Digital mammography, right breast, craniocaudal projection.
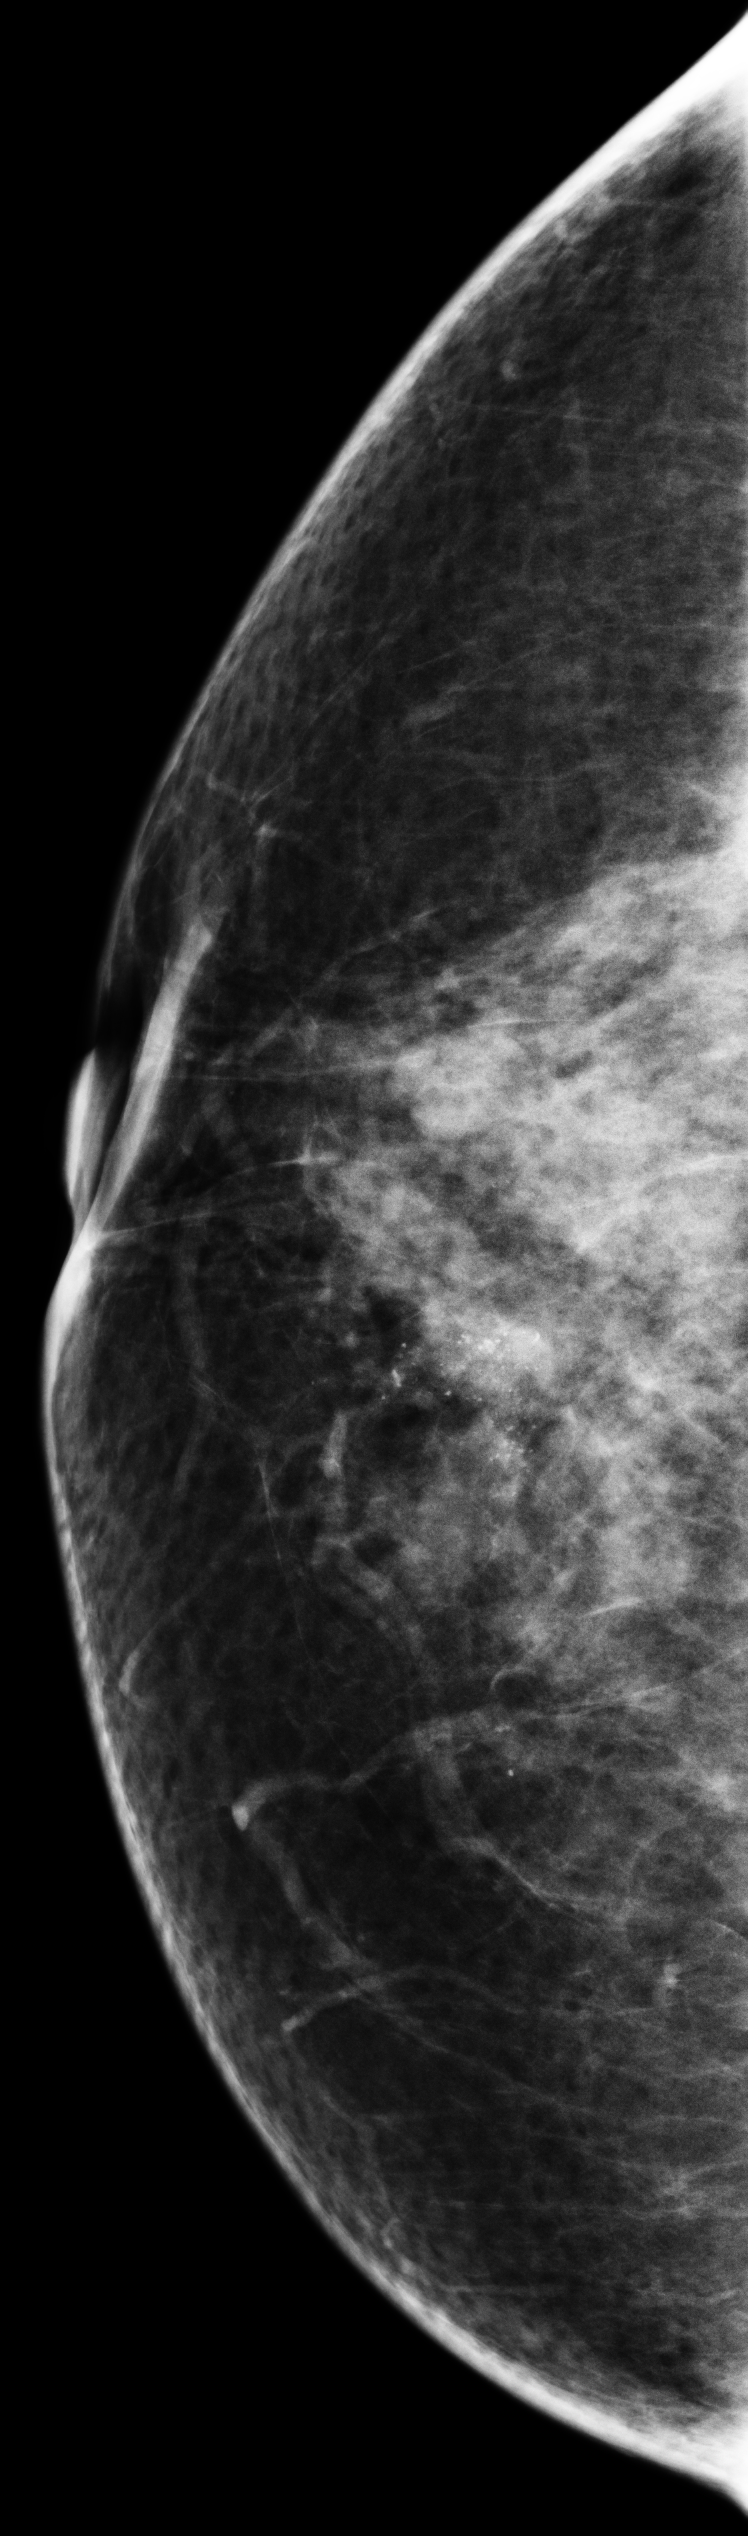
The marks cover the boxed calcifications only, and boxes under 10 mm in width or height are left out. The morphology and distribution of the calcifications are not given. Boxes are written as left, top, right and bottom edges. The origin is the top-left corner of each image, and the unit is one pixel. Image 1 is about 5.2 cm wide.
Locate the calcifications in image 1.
Marked in image 1: microcalcifications, at (left=383, top=1307, right=564, bottom=1500).
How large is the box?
Size of the box: about 13 x 14 mm (width x height).
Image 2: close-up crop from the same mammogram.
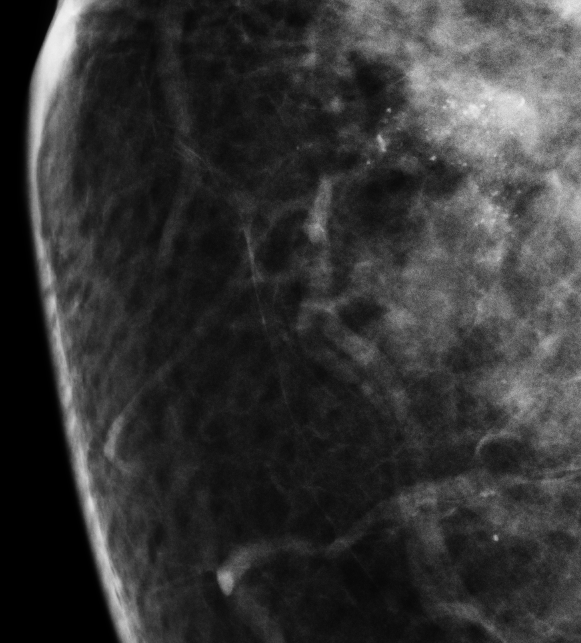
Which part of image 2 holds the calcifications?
Marked in image 2: microcalcifications, at (left=368, top=72, right=549, bottom=265).